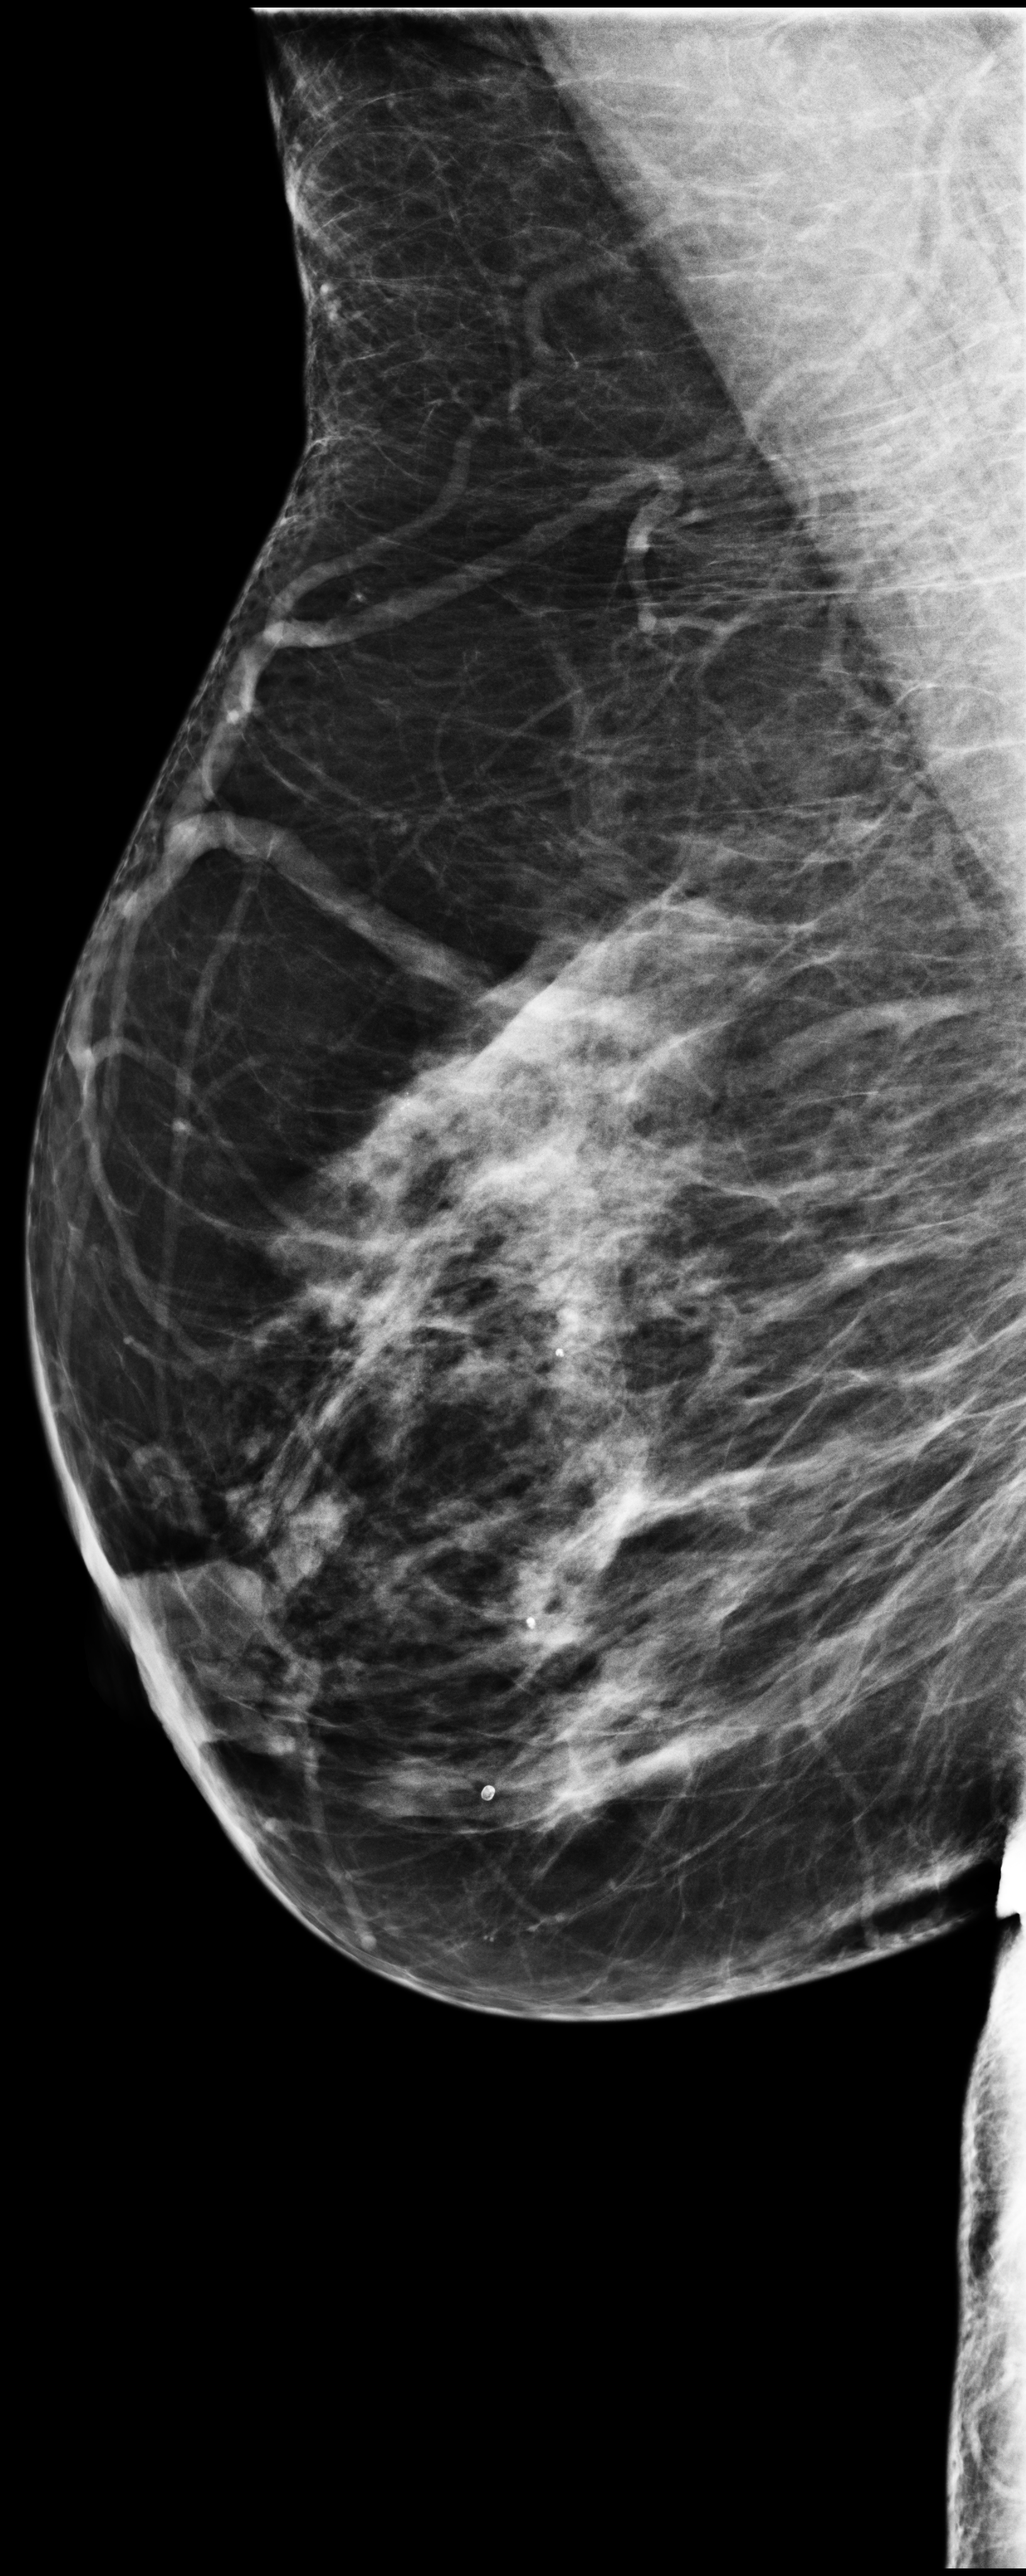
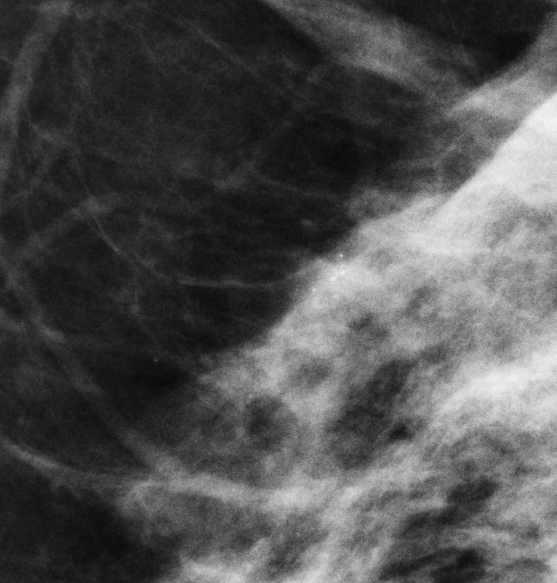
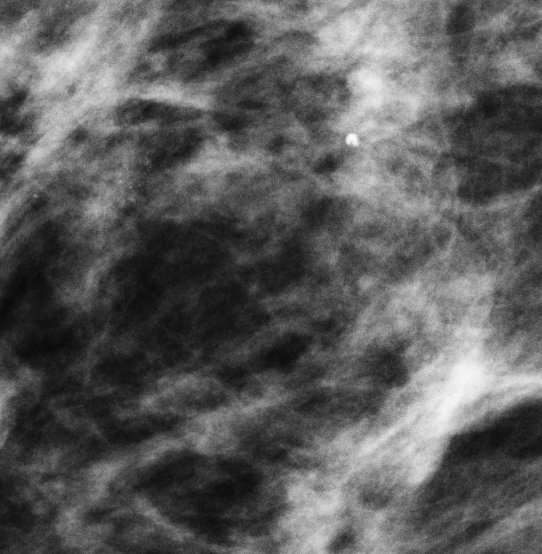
Examination: mammography. Right breast, mediolateral oblique (MLO) view.
Mammography unit: Hologic.
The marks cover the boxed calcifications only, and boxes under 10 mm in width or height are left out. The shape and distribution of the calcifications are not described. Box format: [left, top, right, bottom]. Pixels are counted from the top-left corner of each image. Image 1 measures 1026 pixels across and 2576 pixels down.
Marked calcifications in image 1: [341, 1062, 446, 1155]; [356, 1314, 459, 1413]
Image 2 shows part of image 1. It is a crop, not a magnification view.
Marked calcifications in image 2: [236, 205, 402, 353]
Image 2 contains the first of the boxes listed for image 1.
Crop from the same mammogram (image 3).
Marked calcifications in image 3: [29, 79, 192, 236]
Image 3 contains the second of the boxes listed for image 1.